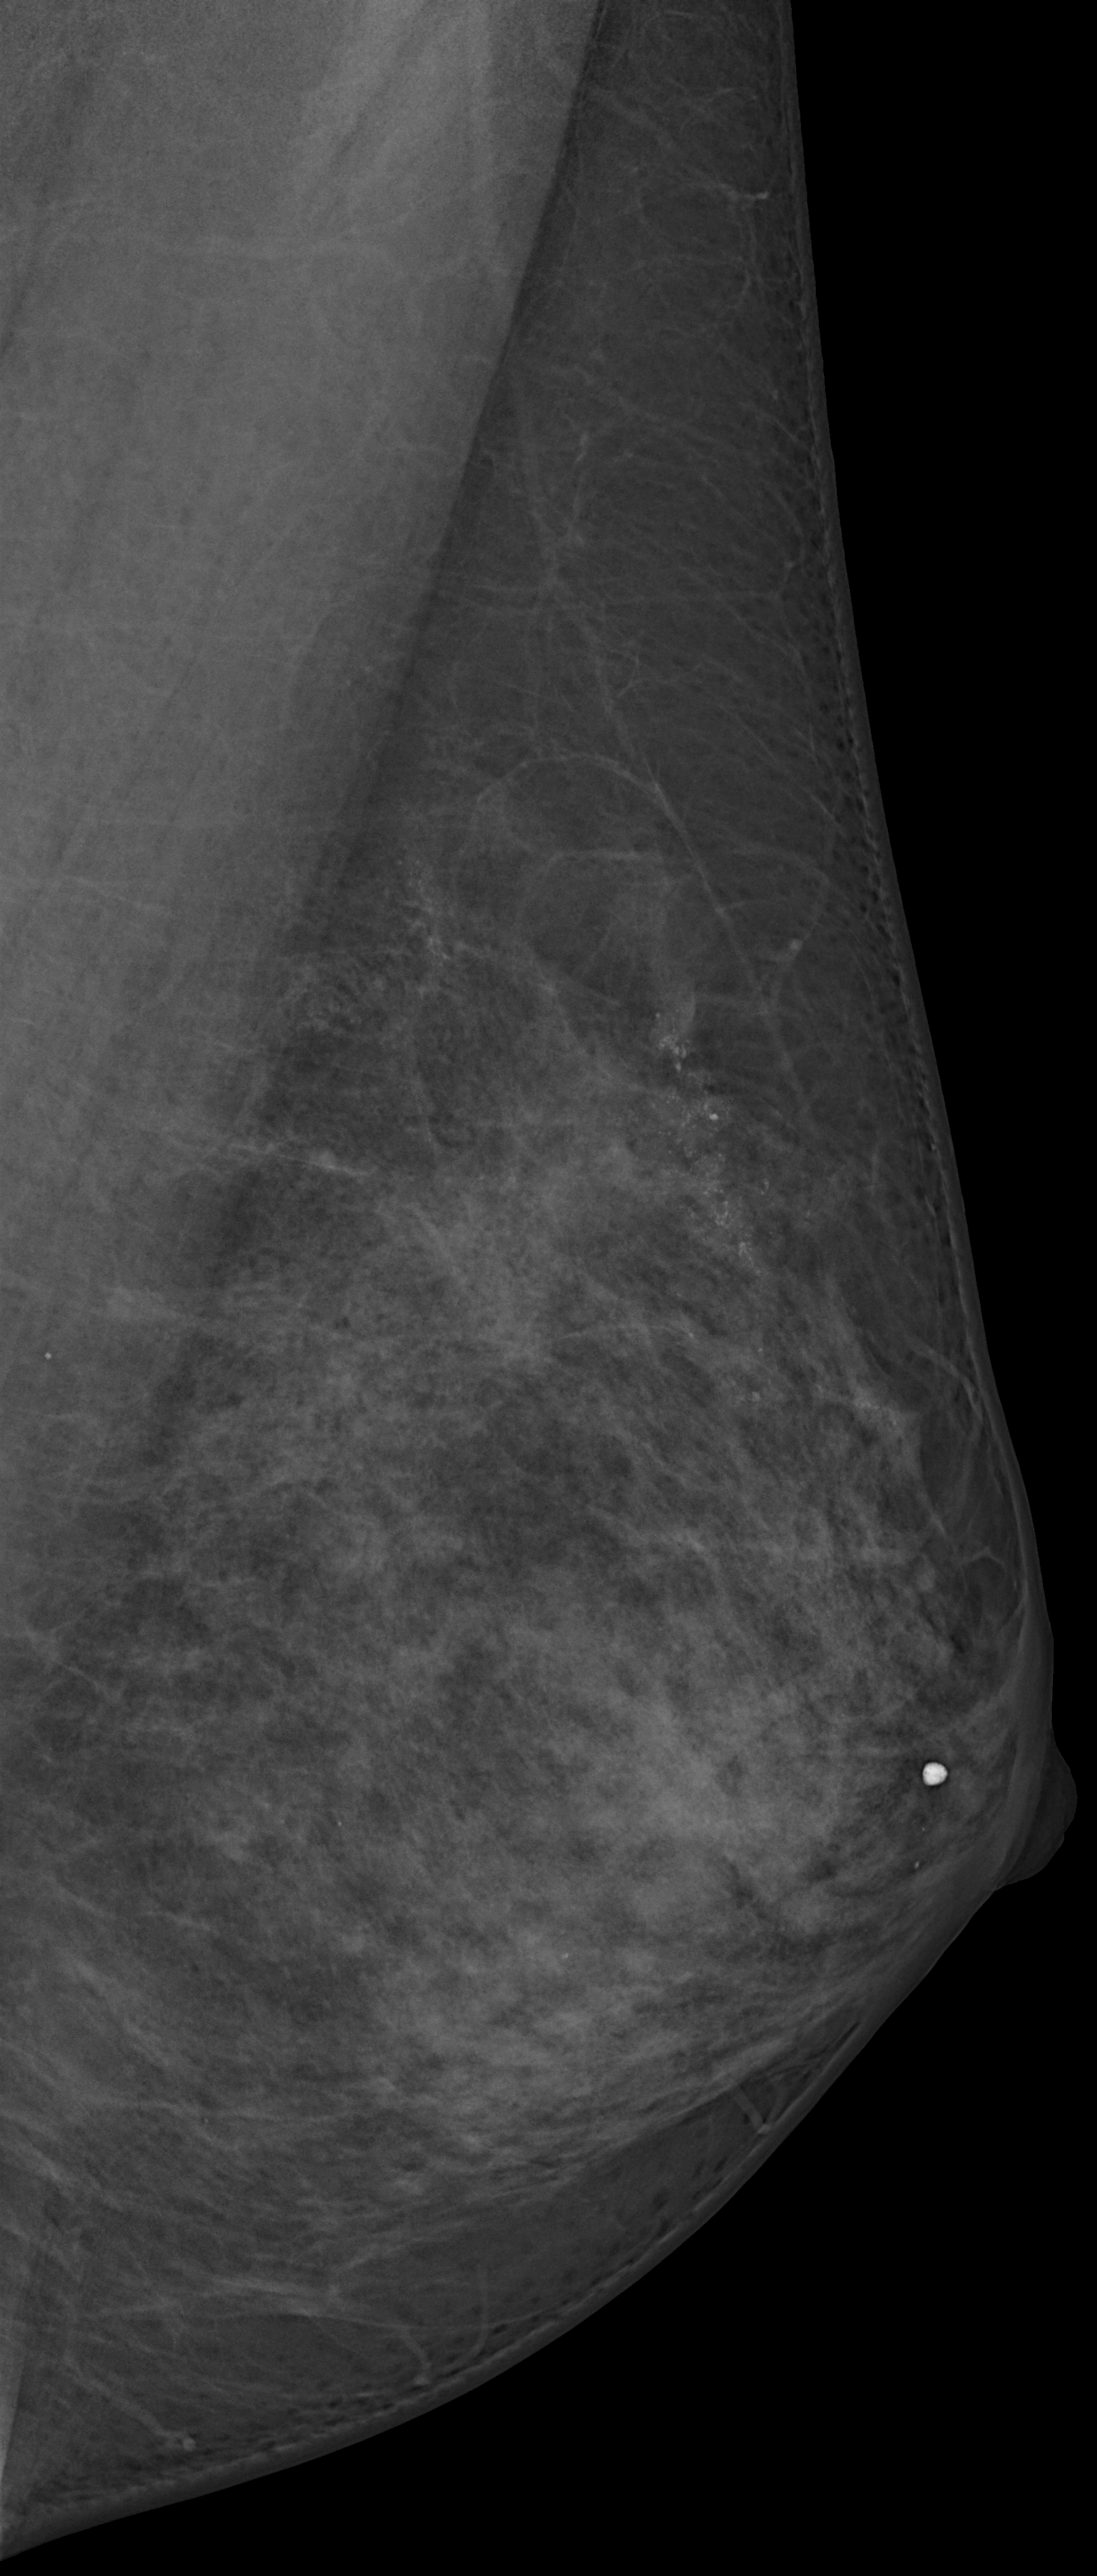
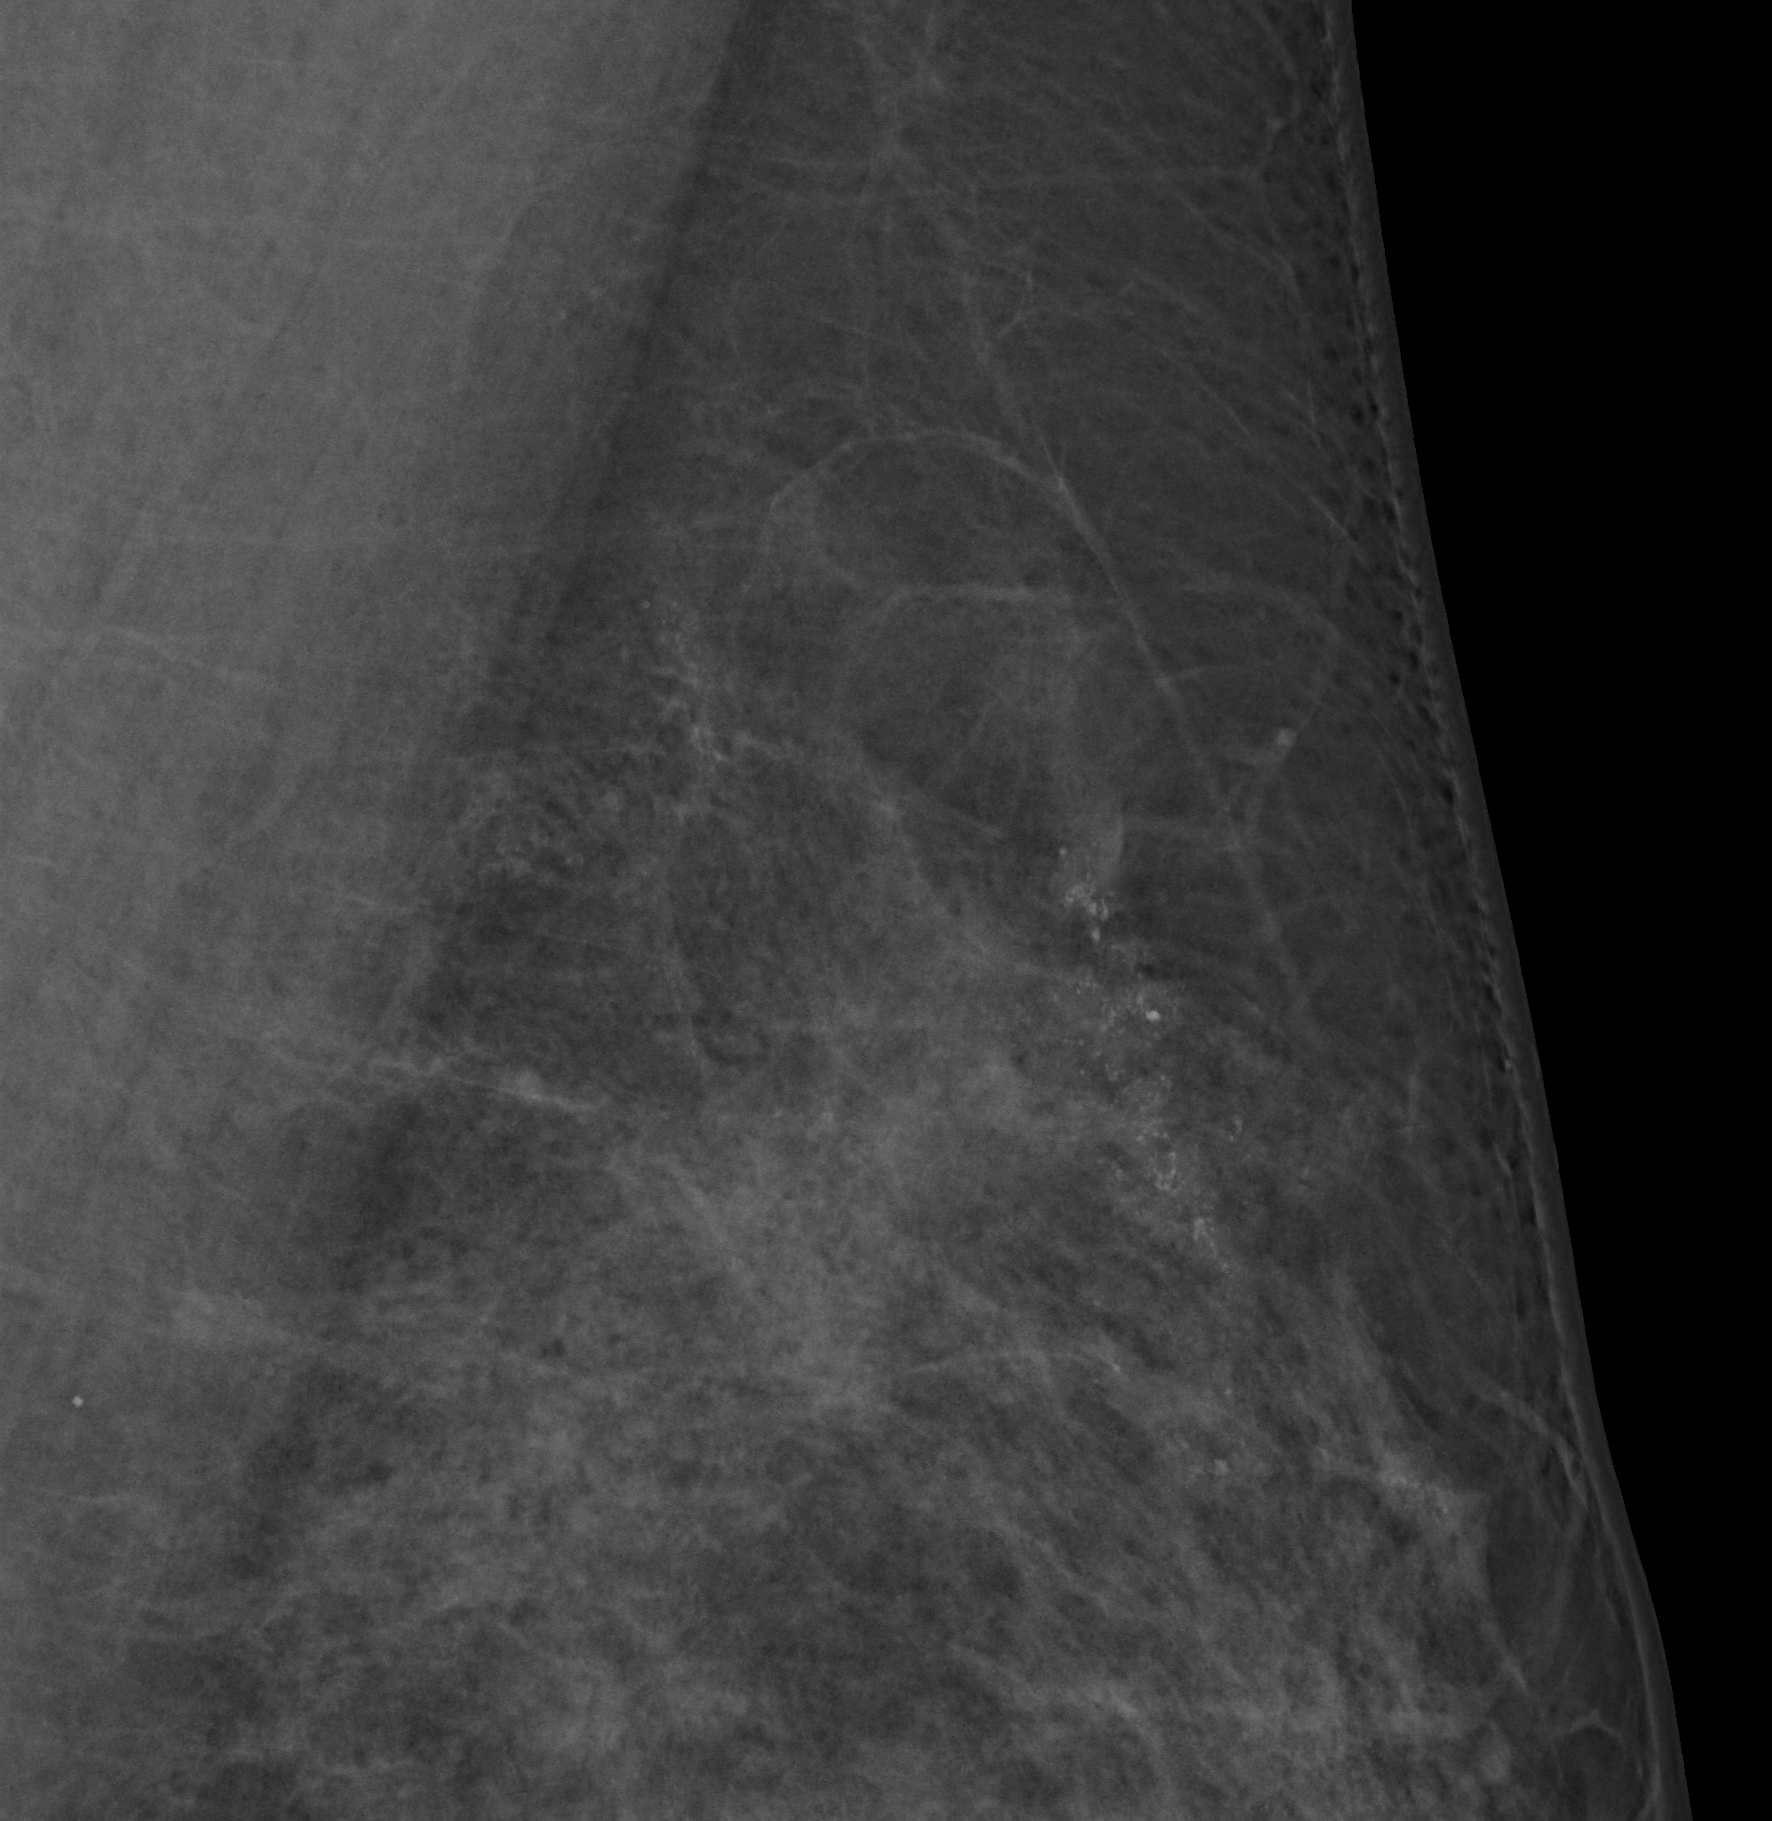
Left MLO mammogram.
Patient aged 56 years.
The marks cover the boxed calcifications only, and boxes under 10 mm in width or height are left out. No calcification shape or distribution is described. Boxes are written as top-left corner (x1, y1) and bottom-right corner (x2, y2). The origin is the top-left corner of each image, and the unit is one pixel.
The radiologists marked microcalcifications in image 1: (x1=394, y1=858, x2=903, y2=1463).
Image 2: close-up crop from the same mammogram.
The marked calcifications lie within (x1=636, y1=597, x2=1459, y2=1574) in image 2.